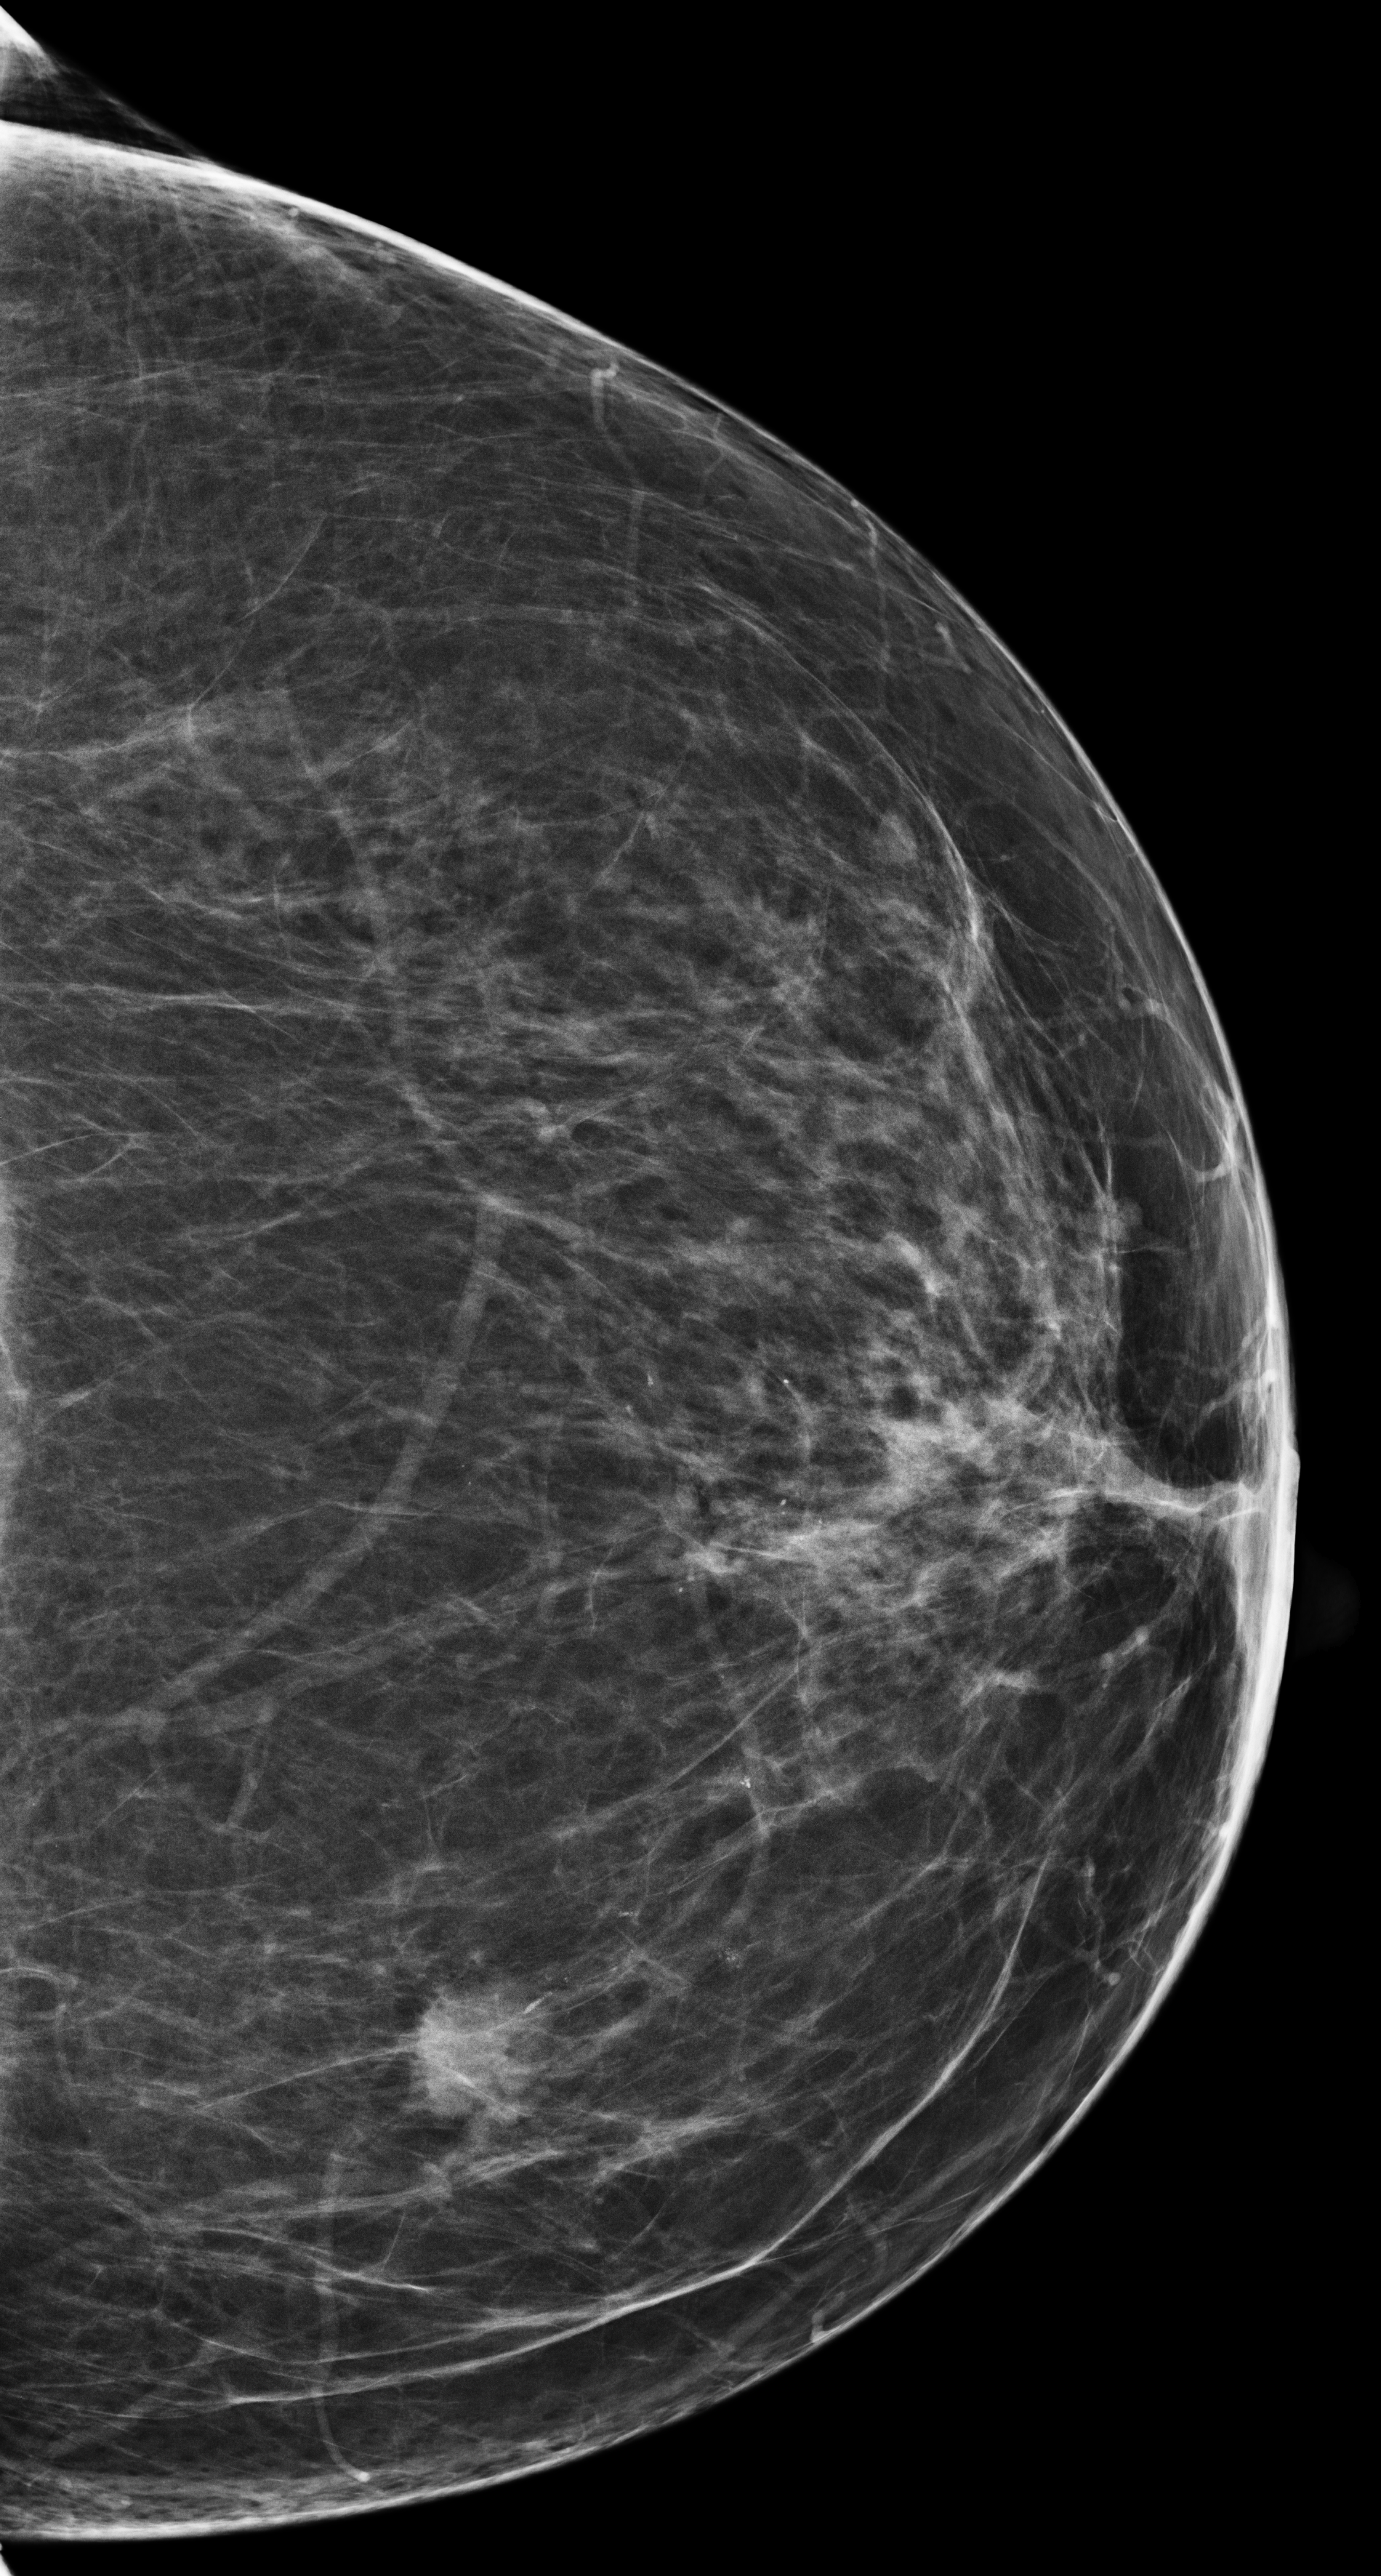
Digital mammography, left breast, CC projection.
Acquired on a Hologic unit.
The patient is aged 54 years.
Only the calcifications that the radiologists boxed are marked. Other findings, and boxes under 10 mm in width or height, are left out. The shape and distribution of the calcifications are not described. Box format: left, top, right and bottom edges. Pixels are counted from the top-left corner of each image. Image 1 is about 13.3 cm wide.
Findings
In image 1, one box marks microcalcifications, at (left=661, top=1462, right=844, bottom=1623).
Size of the box: about 18 x 15 mm (width x height).
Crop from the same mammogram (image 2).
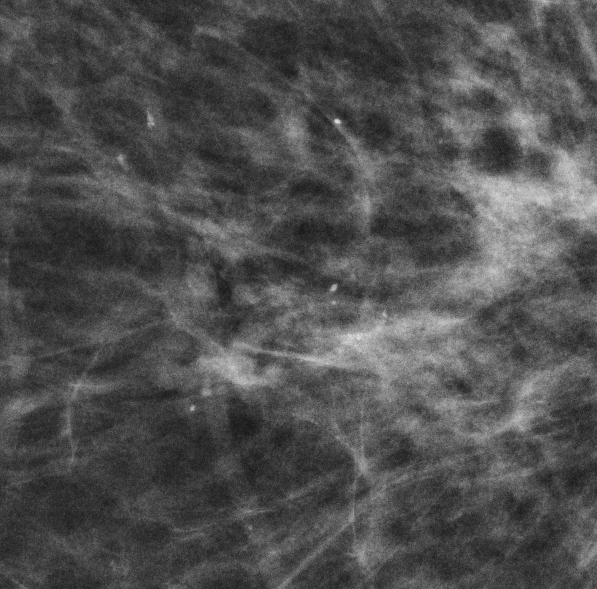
In image 2, the box around the marked calcifications lies at (left=165, top=233, right=417, bottom=454).